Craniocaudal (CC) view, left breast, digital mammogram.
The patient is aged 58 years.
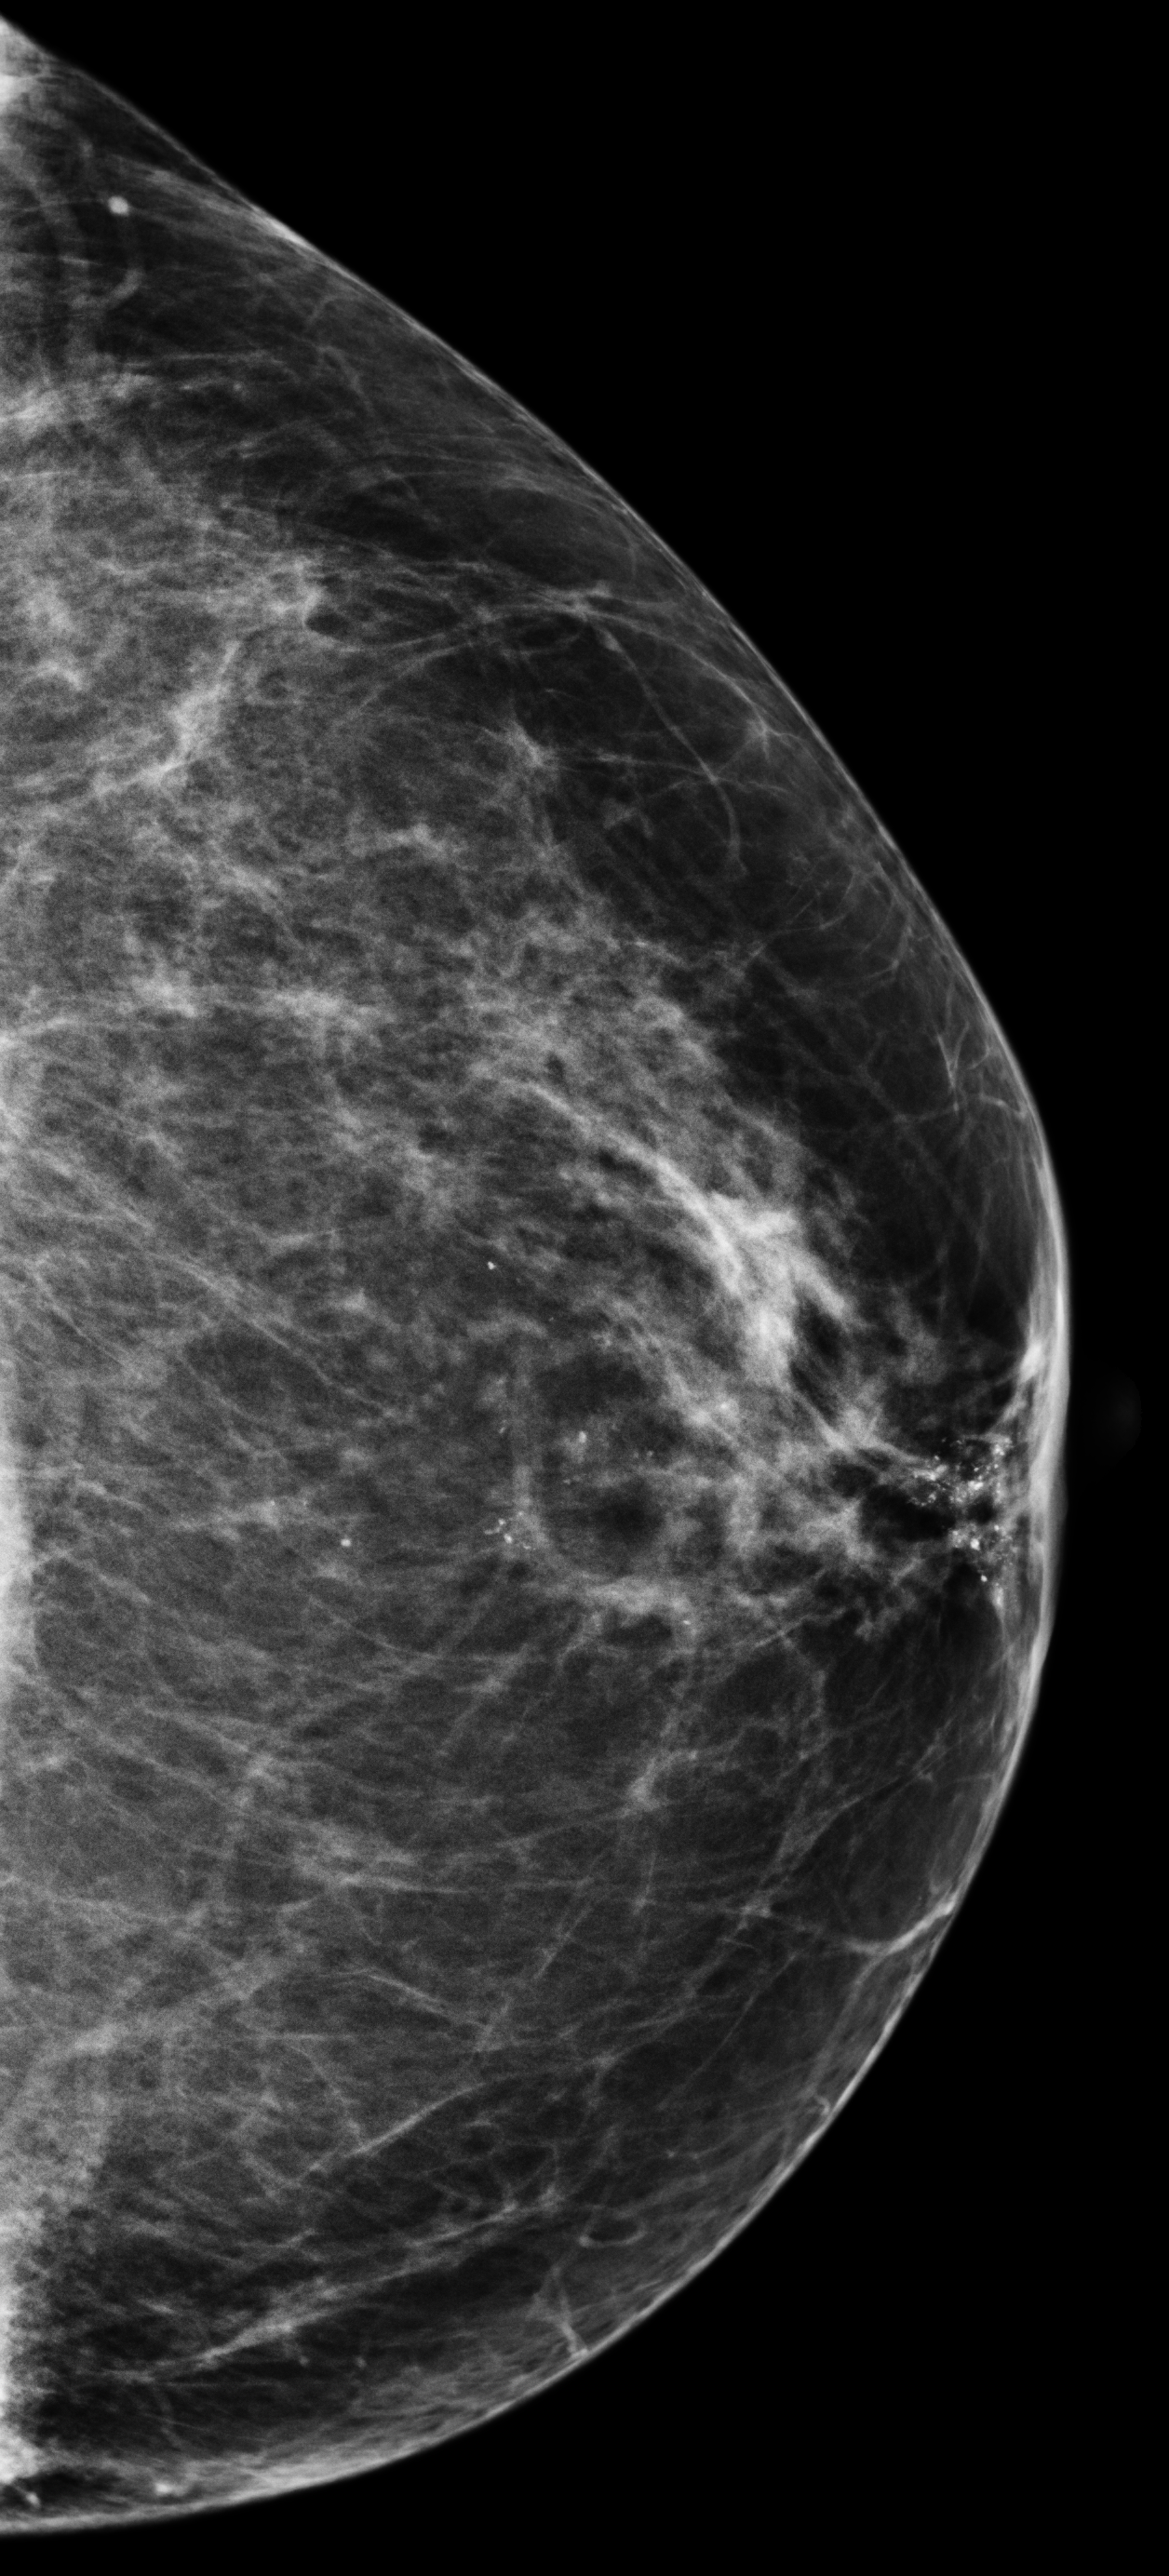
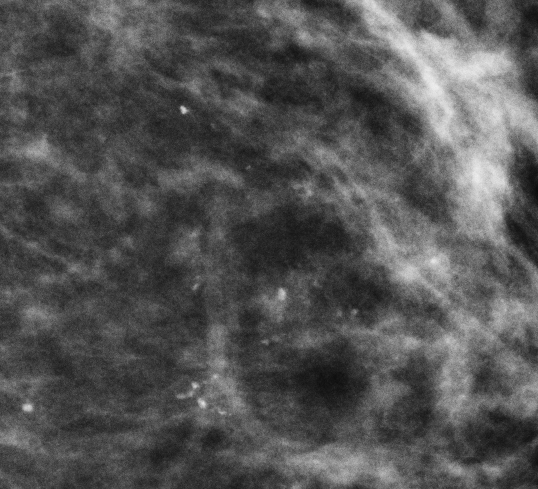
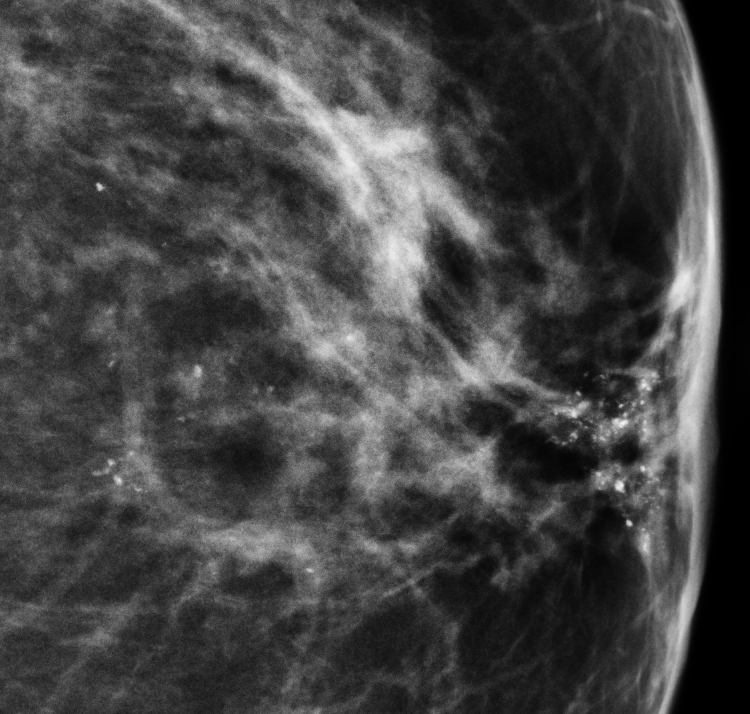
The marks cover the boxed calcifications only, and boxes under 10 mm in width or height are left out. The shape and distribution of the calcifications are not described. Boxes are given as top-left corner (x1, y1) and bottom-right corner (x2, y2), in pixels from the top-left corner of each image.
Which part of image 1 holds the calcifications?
The radiologists marked microcalcifications in image 1: {"x1": 478, "y1": 1354, "x2": 680, "y2": 1590} and {"x1": 880, "y1": 1340, "x2": 1050, "y2": 1648}.
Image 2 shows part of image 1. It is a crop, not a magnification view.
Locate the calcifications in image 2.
The radiologists marked microcalcifications in image 2: {"x1": 170, "y1": 205, "x2": 387, "y2": 458}.
Image 2 contains the first of the boxes listed for image 1.
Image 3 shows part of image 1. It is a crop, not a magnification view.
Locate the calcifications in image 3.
Marked in image 3: microcalcifications, at {"x1": 86, "y1": 282, "x2": 303, "y2": 535} and {"x1": 517, "y1": 267, "x2": 700, "y2": 598}.